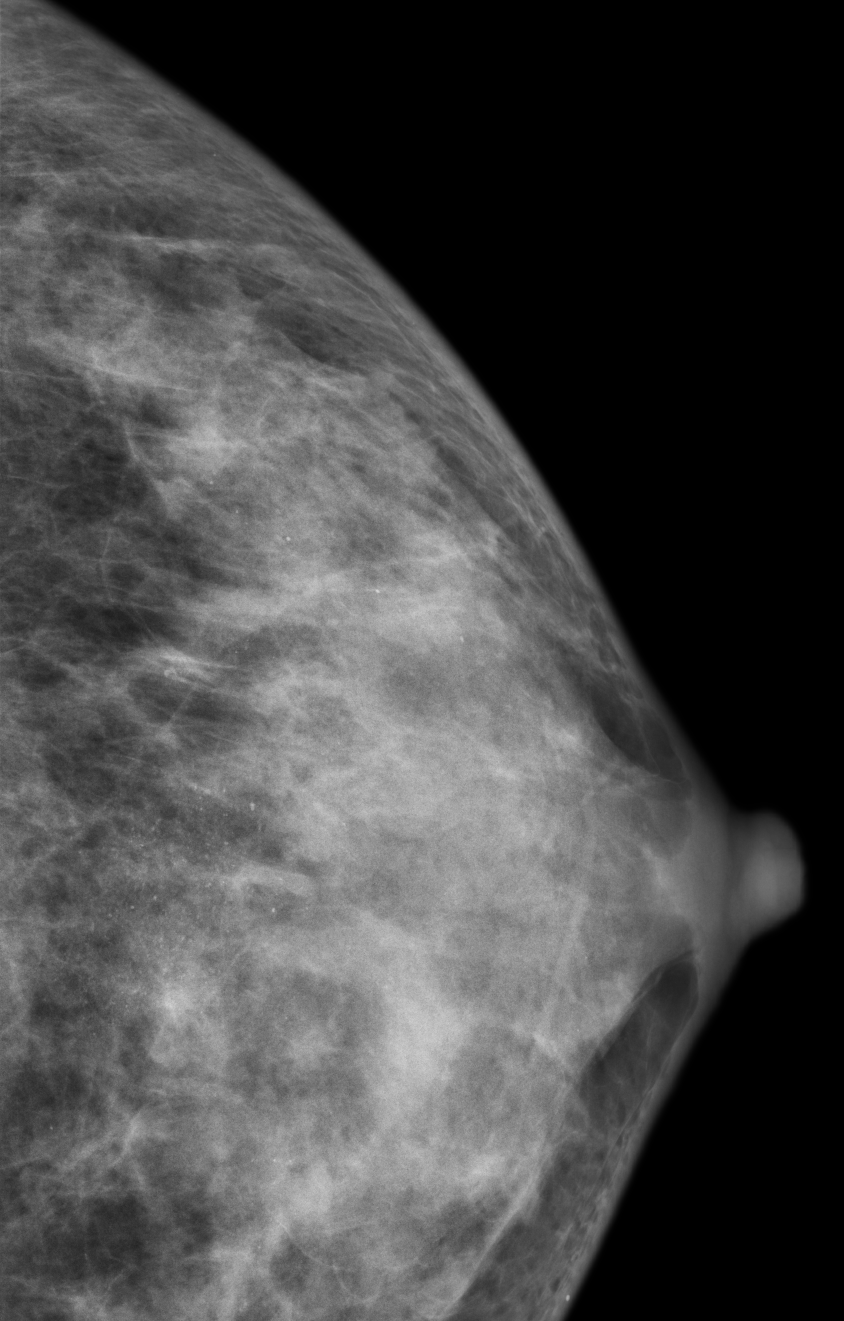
This image is cropped from a mammogram.
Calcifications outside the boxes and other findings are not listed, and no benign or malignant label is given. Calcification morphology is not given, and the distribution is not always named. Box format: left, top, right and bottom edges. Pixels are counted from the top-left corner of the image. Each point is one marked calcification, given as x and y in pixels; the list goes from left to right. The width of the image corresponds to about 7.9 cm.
Marked: microcalcifications, at {"left": 4, "top": 770, "right": 353, "bottom": 1042}.
Size of the box: about 33 x 26 mm (width x height).
The radiologists marked 46 calcifications individually, at {"x": 71, "y": 838}, {"x": 80, "y": 852}, {"x": 85, "y": 1001}, {"x": 94, "y": 1034}, {"x": 110, "y": 915}, {"x": 117, "y": 910}, {"x": 119, "y": 975}, {"x": 122, "y": 992}, {"x": 126, "y": 1006}, {"x": 131, "y": 841}, {"x": 132, "y": 828}, {"x": 132, "y": 907}, {"x": 134, "y": 991}, {"x": 141, "y": 845}, {"x": 153, "y": 828}, {"x": 154, "y": 840}, {"x": 155, "y": 897}, {"x": 158, "y": 820}, {"x": 161, "y": 939}, {"x": 161, "y": 946}, {"x": 165, "y": 969}, {"x": 182, "y": 938}, {"x": 183, "y": 860}, {"x": 189, "y": 834}, {"x": 195, "y": 786}, {"x": 199, "y": 798}, {"x": 201, "y": 809}, {"x": 201, "y": 1012}, {"x": 206, "y": 856}, {"x": 207, "y": 790}, {"x": 208, "y": 833}, {"x": 208, "y": 844}, {"x": 209, "y": 884}, {"x": 213, "y": 838}, {"x": 213, "y": 908}, {"x": 223, "y": 882}, {"x": 224, "y": 790}, {"x": 224, "y": 815}, {"x": 226, "y": 843}, {"x": 233, "y": 865}, {"x": 252, "y": 805}, {"x": 273, "y": 910}, {"x": 274, "y": 936}, {"x": 280, "y": 879}, {"x": 301, "y": 888}, {"x": 311, "y": 894}.